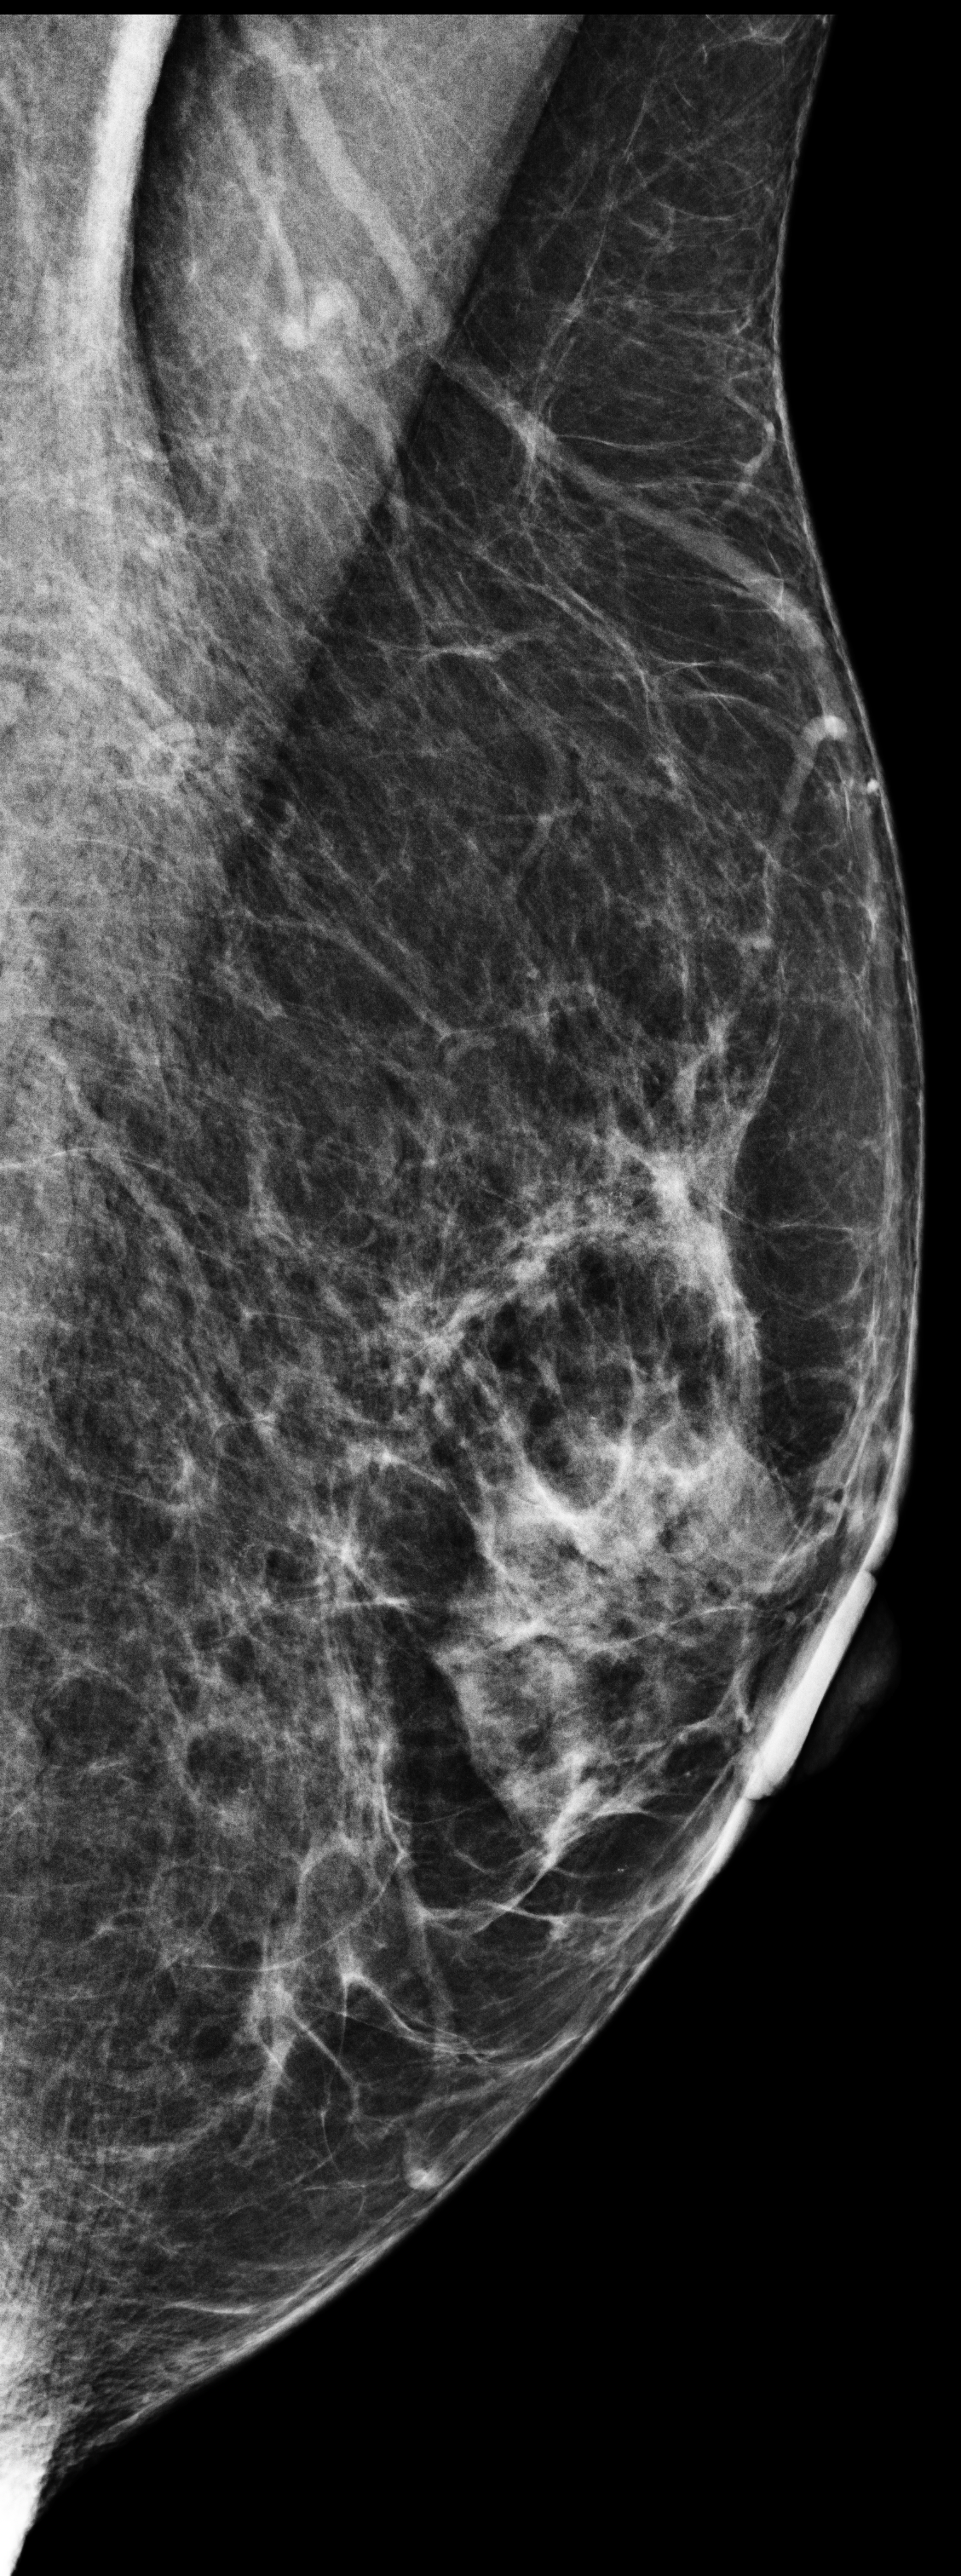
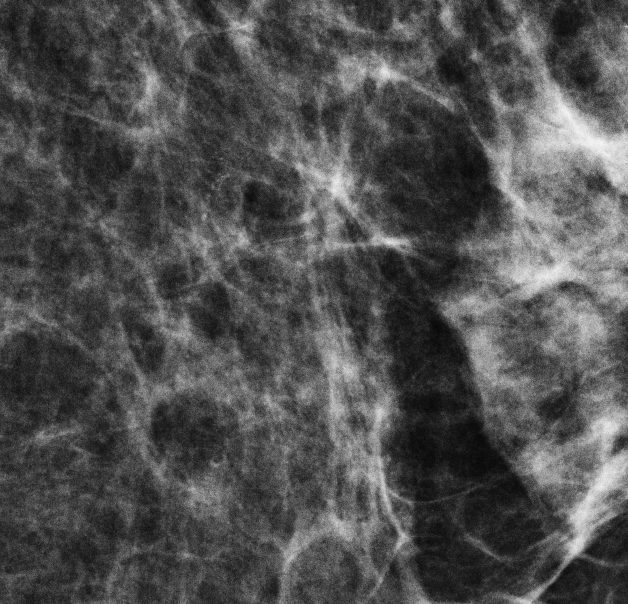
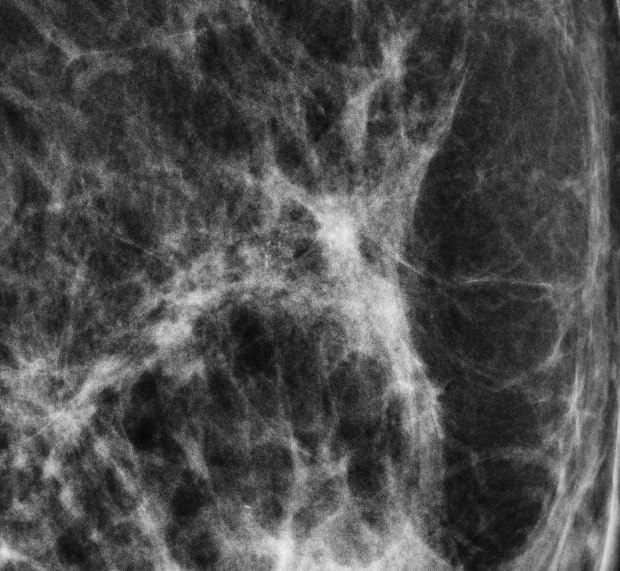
Examination: mammography. Left breast, mediolateral oblique view.
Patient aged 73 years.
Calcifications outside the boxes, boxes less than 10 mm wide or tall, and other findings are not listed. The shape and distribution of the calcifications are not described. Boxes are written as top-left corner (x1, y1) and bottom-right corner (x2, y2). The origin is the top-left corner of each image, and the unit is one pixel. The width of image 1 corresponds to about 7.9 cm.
The radiologists marked microcalcifications in image 1: (x1=187, y1=1484, x2=313, y2=1632) and (x1=503, y1=1097, x2=751, y2=1293).
The boxes measure about 10 x 12 mm and 20 x 16 mm (width x height).
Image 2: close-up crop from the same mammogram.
Microcalcifications are marked in image 2 (one box): (x1=151, y1=104, x2=298, y2=278).
Image 2 contains the first of the boxes listed for image 1.
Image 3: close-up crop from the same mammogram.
Within this crop (image 3) the box around the marked calcifications lies at (x1=141, y1=130, x2=432, y2=360).
Image 3 contains the second of the boxes listed for image 1.